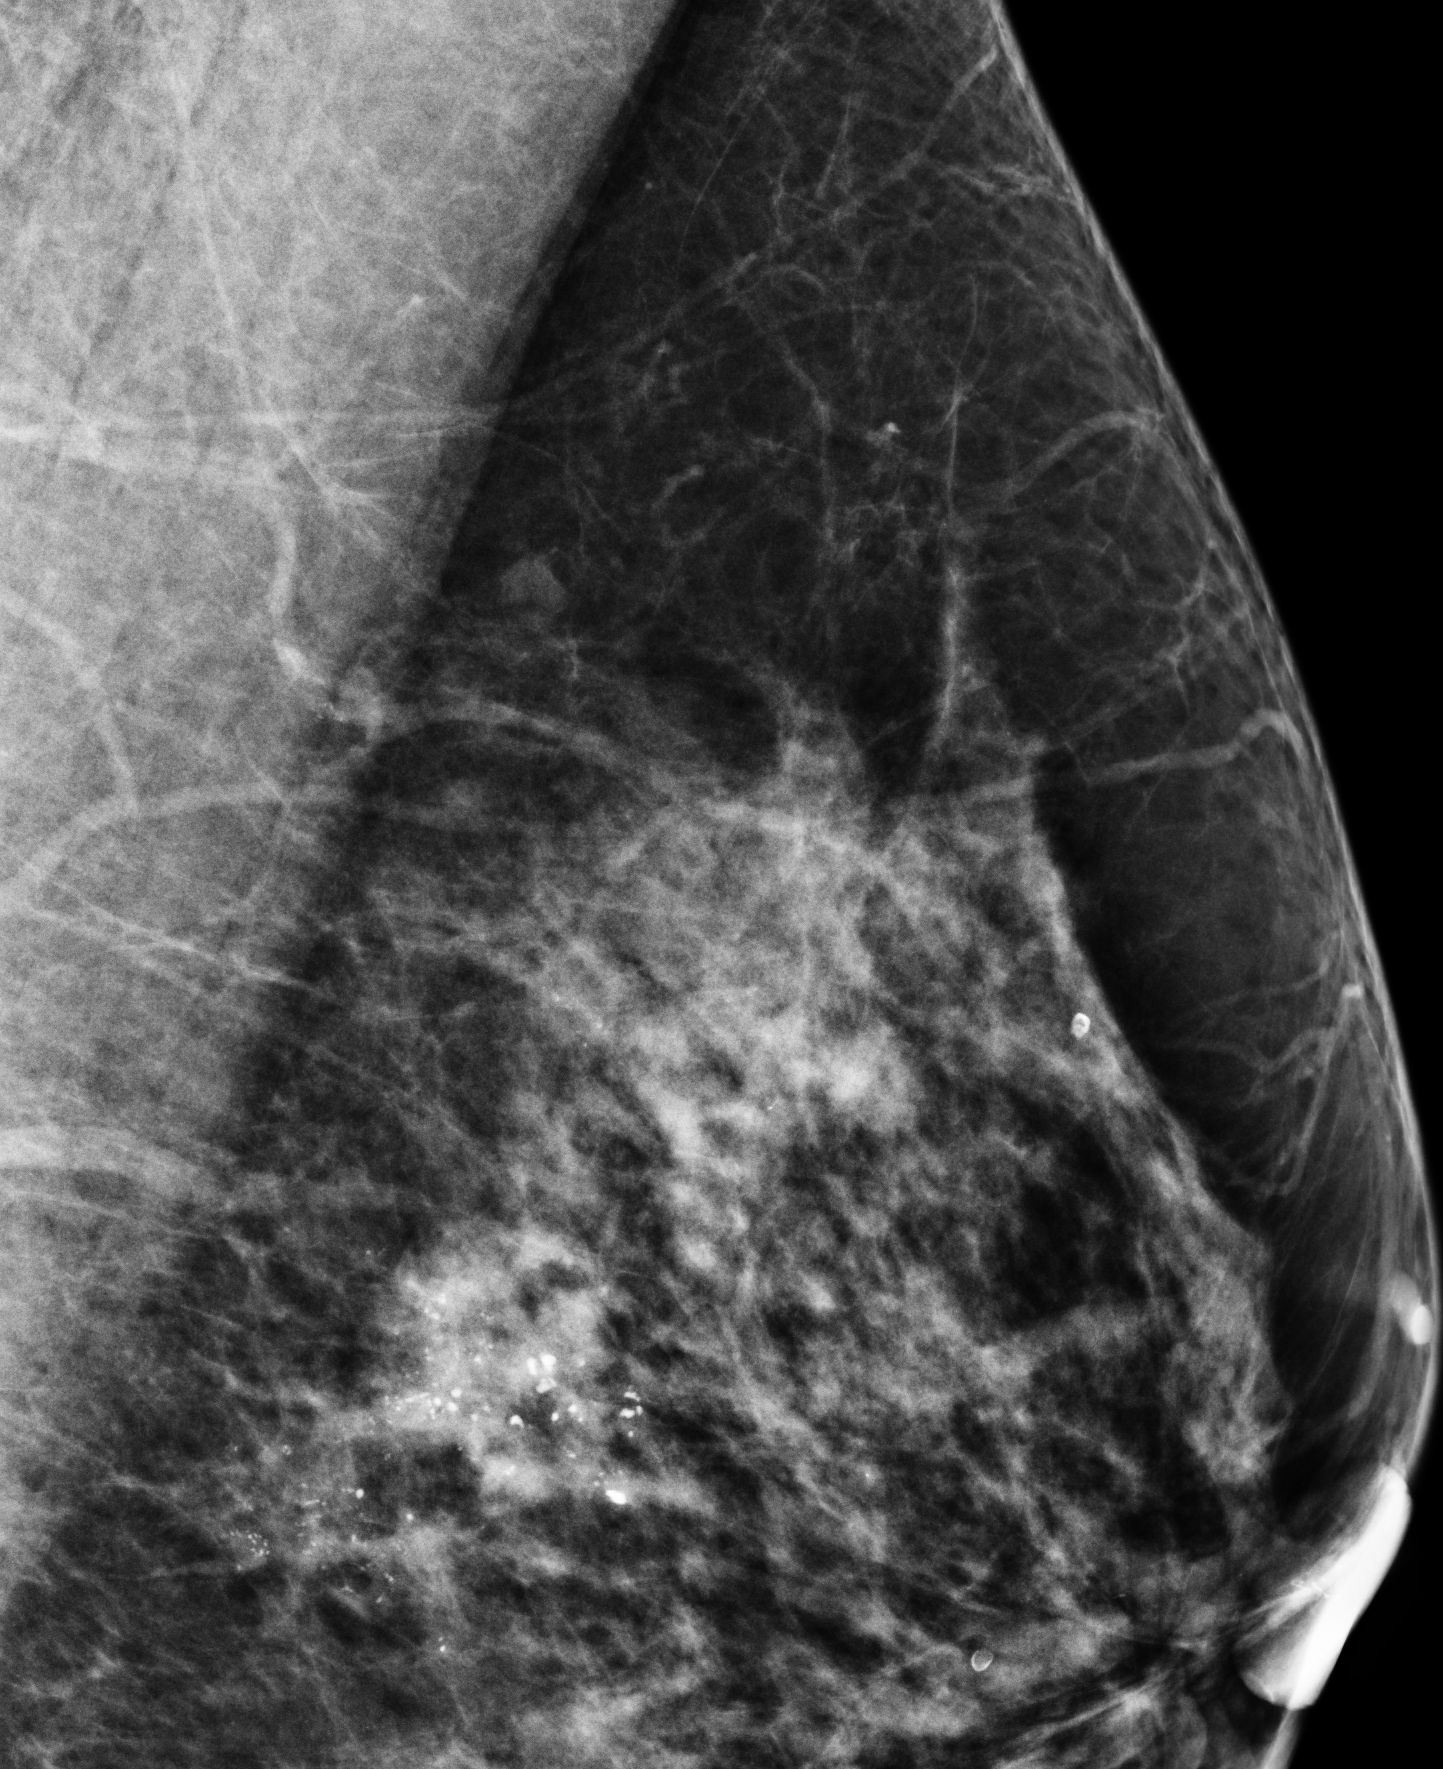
This image is cropped from a mammogram.
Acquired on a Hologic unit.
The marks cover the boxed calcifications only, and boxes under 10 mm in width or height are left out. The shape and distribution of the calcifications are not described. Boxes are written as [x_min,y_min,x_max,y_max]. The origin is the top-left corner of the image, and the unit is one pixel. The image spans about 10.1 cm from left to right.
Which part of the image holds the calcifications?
Marked: microcalcifications, at [202,1276,671,1681].
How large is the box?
Size of the box: about 33 x 28 mm (width x height).